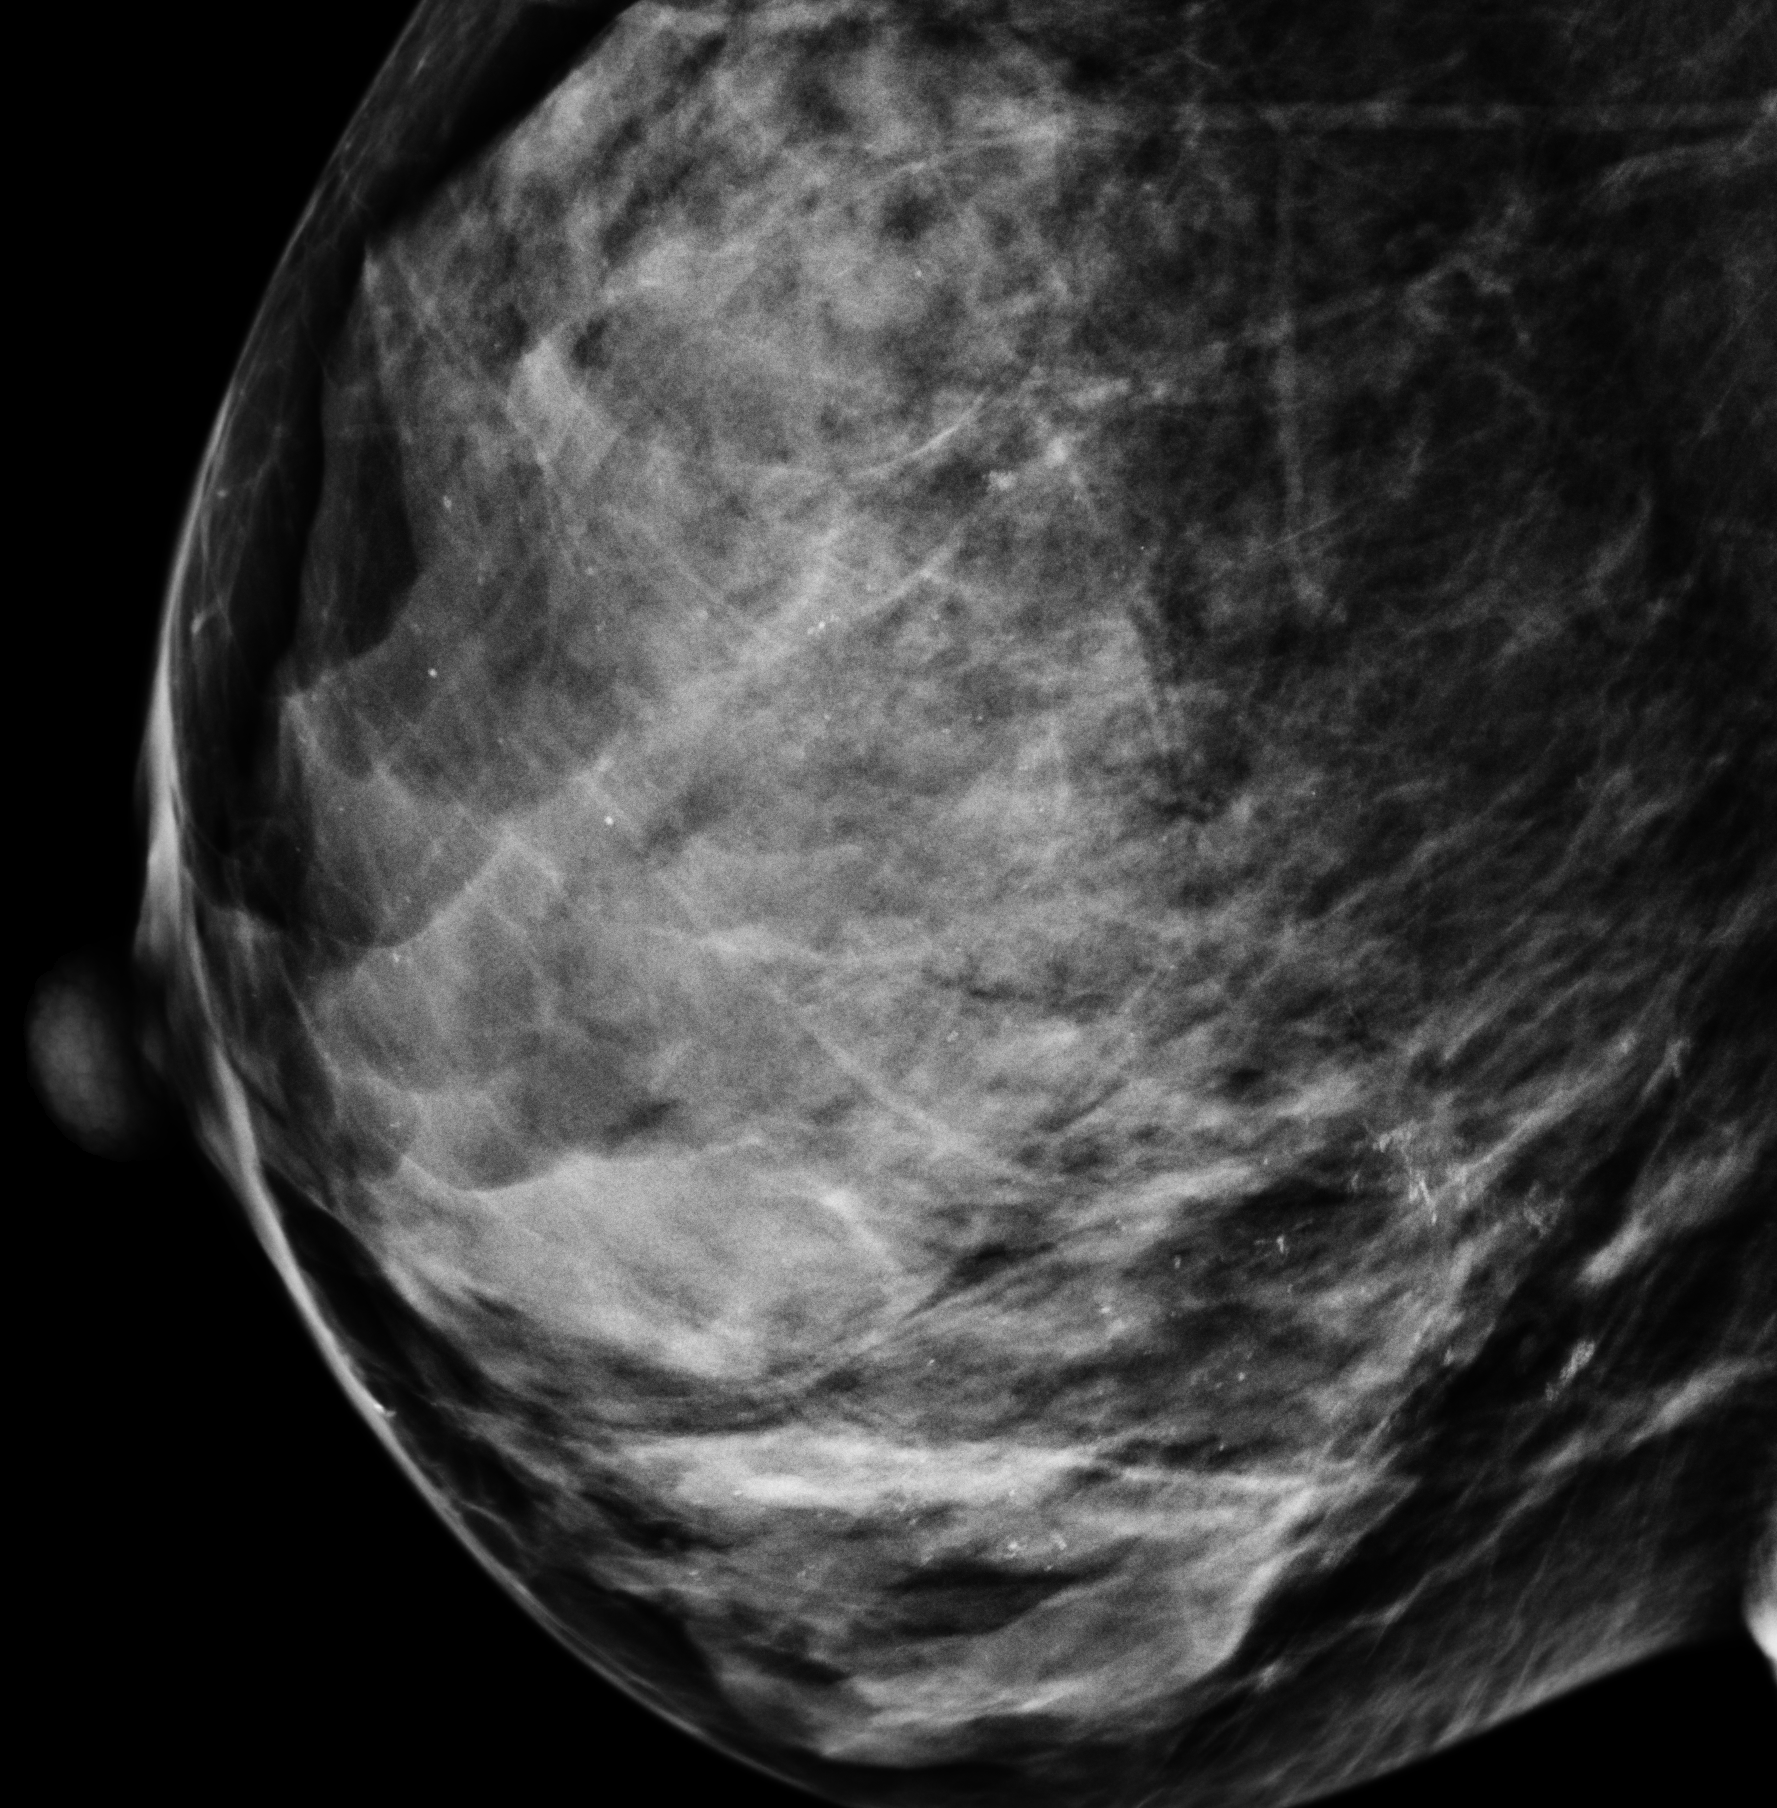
Part of a mammogram, cropped from the full view.
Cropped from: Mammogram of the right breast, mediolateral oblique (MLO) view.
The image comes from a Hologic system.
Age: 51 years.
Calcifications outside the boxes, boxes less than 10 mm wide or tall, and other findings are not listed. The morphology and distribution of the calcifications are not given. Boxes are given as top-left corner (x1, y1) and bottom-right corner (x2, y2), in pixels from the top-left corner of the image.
Marked microcalcifications: {"x1": 700, "y1": 1208, "x2": 1291, "y2": 1645}; {"x1": 1365, "y1": 1078, "x2": 1570, "y2": 1263}